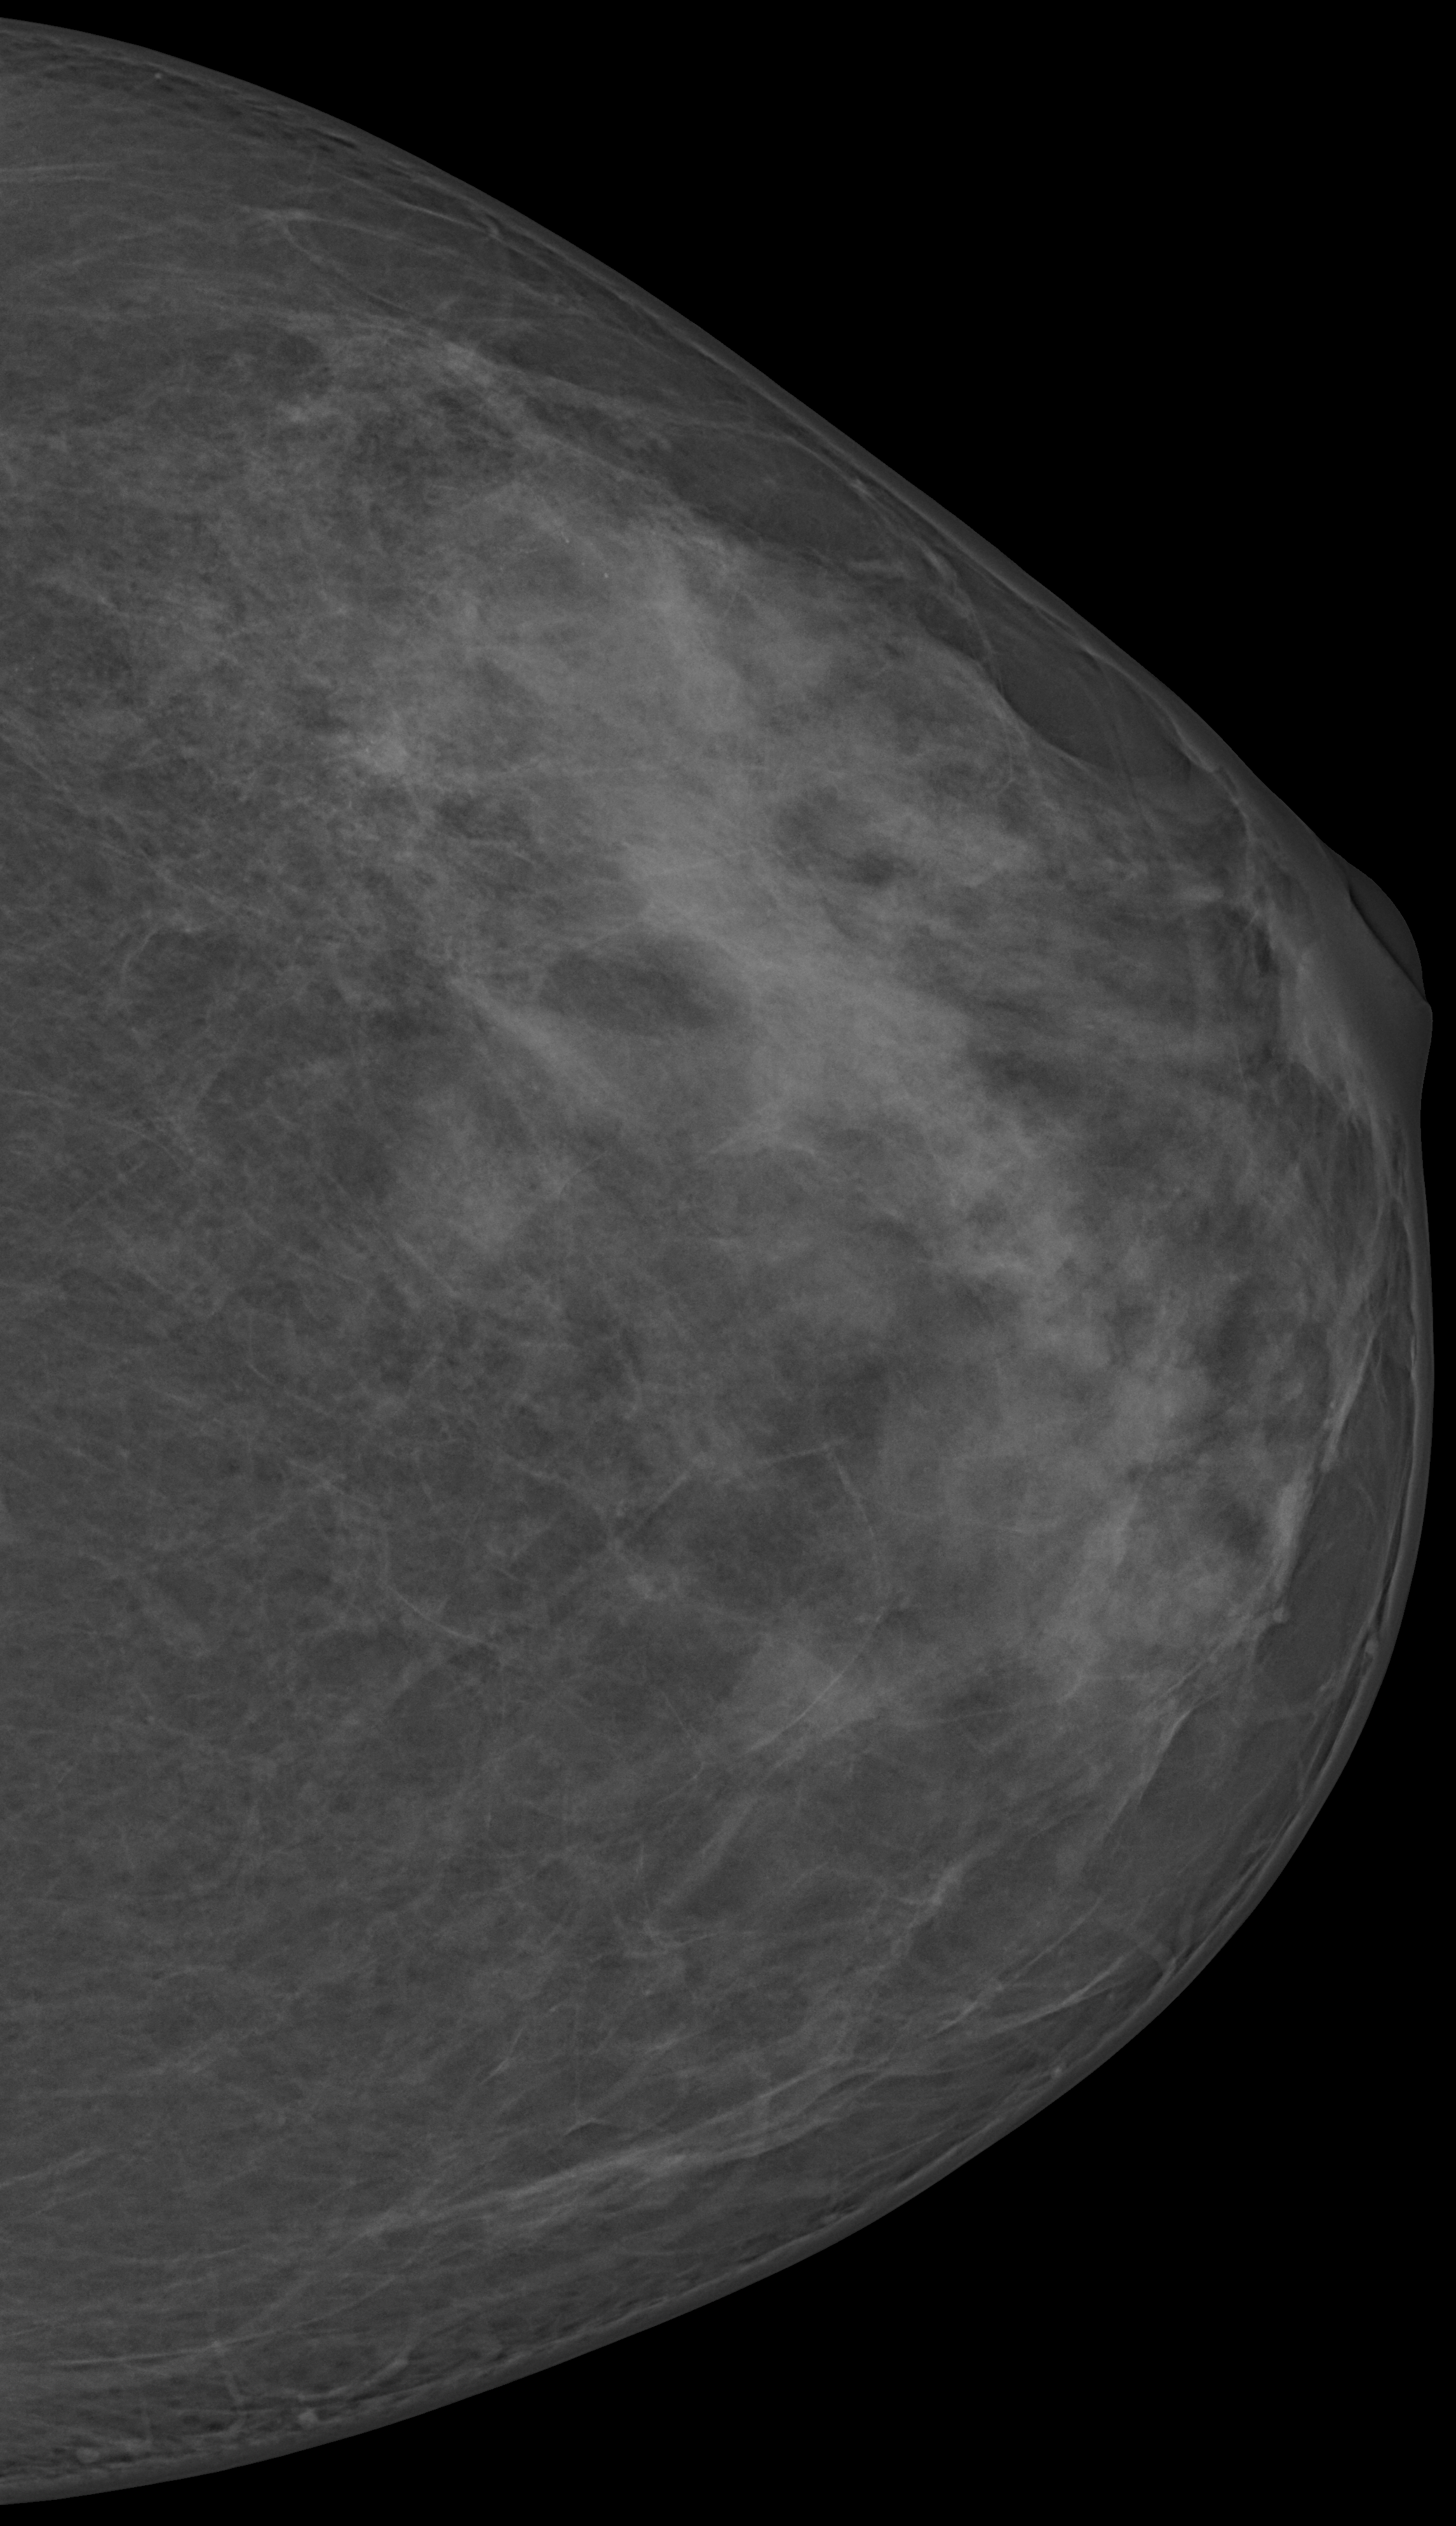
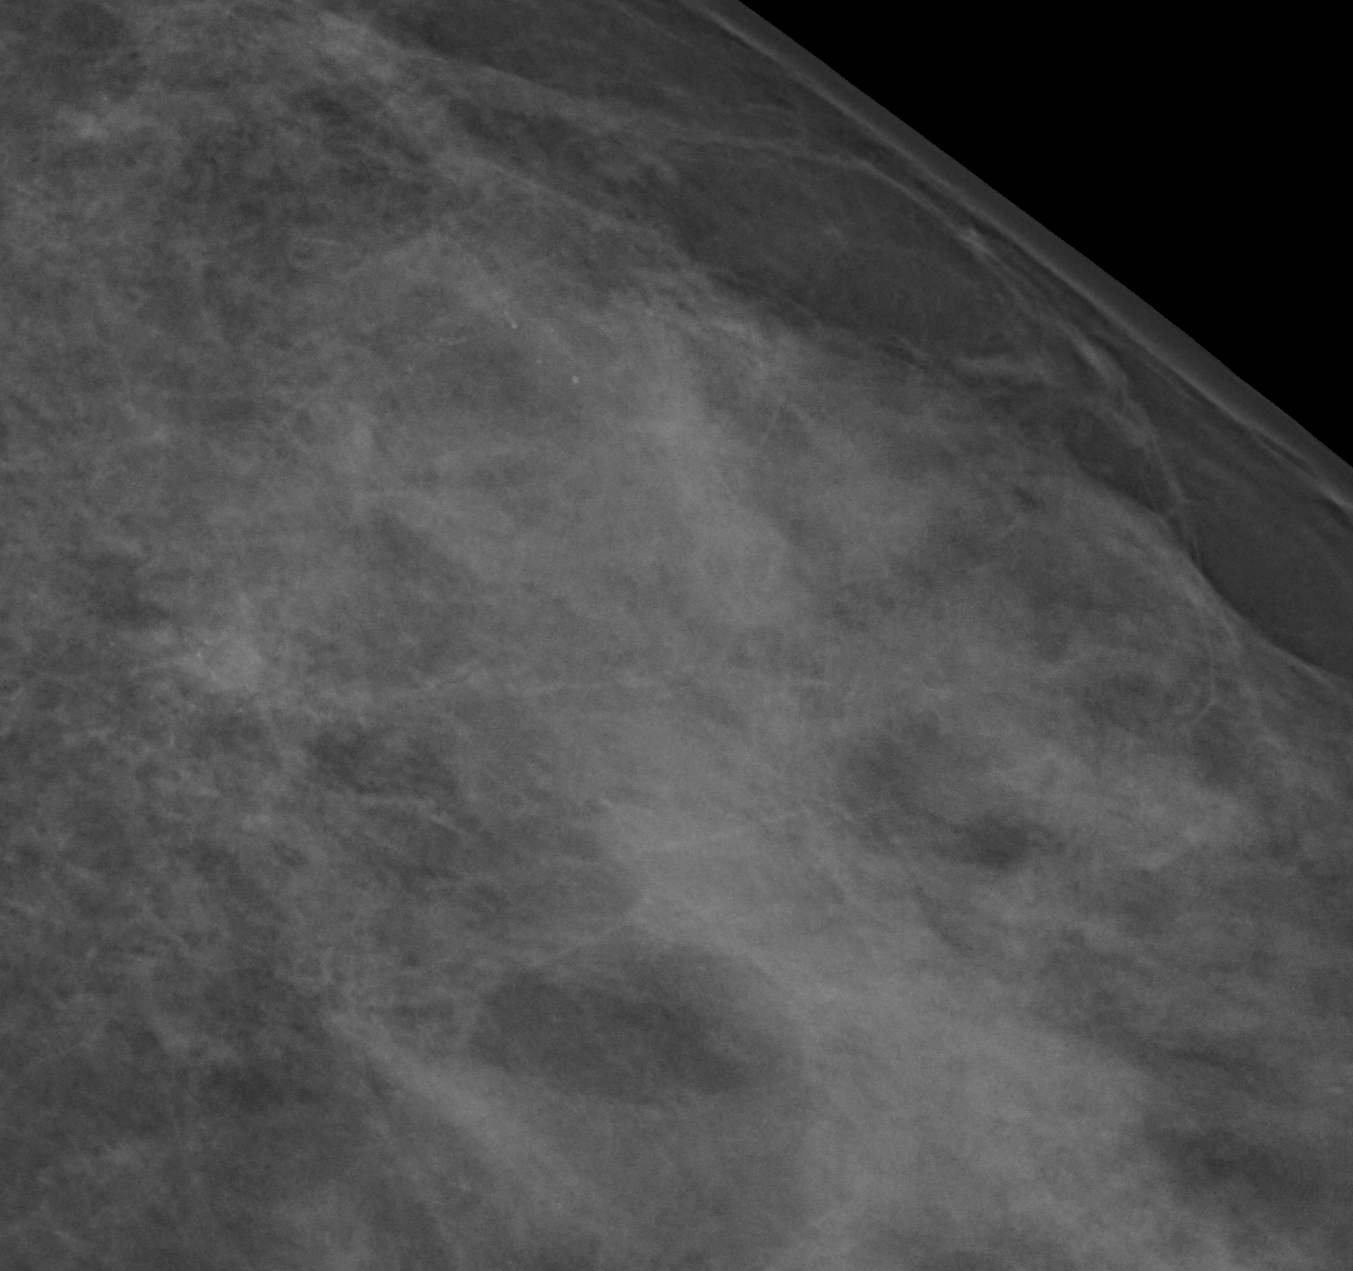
Examination: mammography. Left breast, craniocaudal view.
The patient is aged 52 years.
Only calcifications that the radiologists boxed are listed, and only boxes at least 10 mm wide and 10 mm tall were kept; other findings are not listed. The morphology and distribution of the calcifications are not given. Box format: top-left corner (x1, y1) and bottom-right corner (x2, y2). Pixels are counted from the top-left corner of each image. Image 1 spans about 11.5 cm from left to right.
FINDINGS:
Microcalcifications are marked in image 1 (one box): {"x1": 328, "y1": 461, "x2": 663, "y2": 798}.
Size of the box: about 26 x 26 mm (width x height).
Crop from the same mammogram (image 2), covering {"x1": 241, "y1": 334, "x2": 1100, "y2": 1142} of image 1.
The marked calcifications lie within {"x1": 137, "y1": 200, "x2": 665, "y2": 730} in image 2.